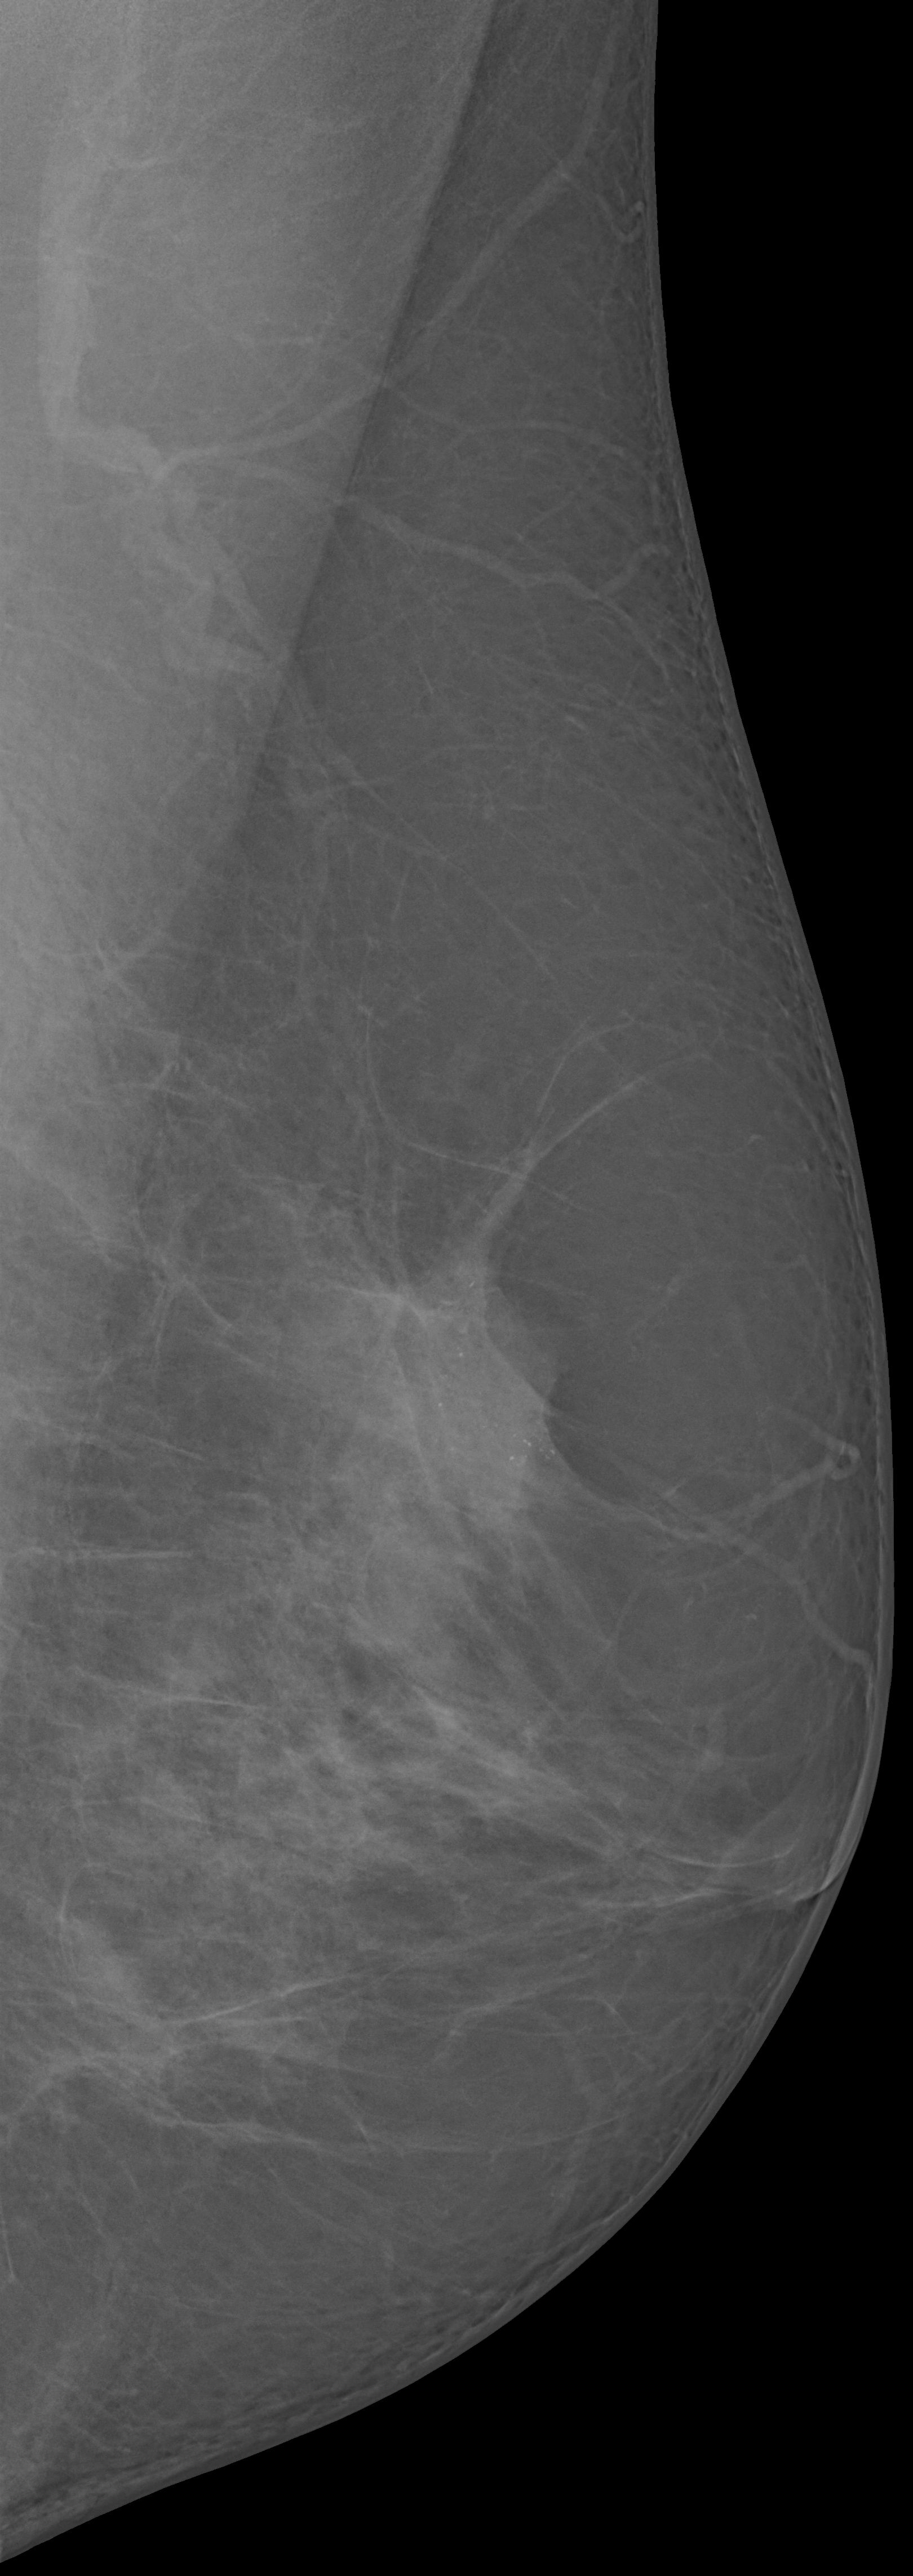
Mammogram of the left breast, mediolateral oblique view.
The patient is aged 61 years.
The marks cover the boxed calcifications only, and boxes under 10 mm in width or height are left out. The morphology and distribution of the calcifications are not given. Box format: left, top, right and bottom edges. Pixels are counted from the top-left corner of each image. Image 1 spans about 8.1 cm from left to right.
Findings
Marked in image 1: calcifications, at (left=407, top=1266, right=574, bottom=1478).
The box measures about 15 x 19 mm (width x height).
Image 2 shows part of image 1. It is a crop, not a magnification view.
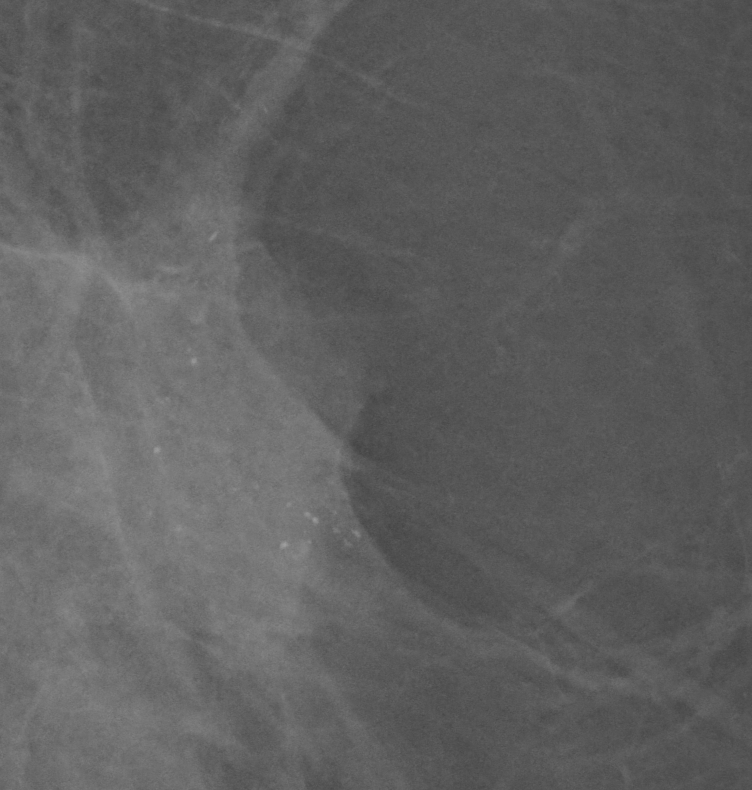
Within this crop (image 2) the box around the marked calcifications lies at (left=98, top=204, right=394, bottom=580).